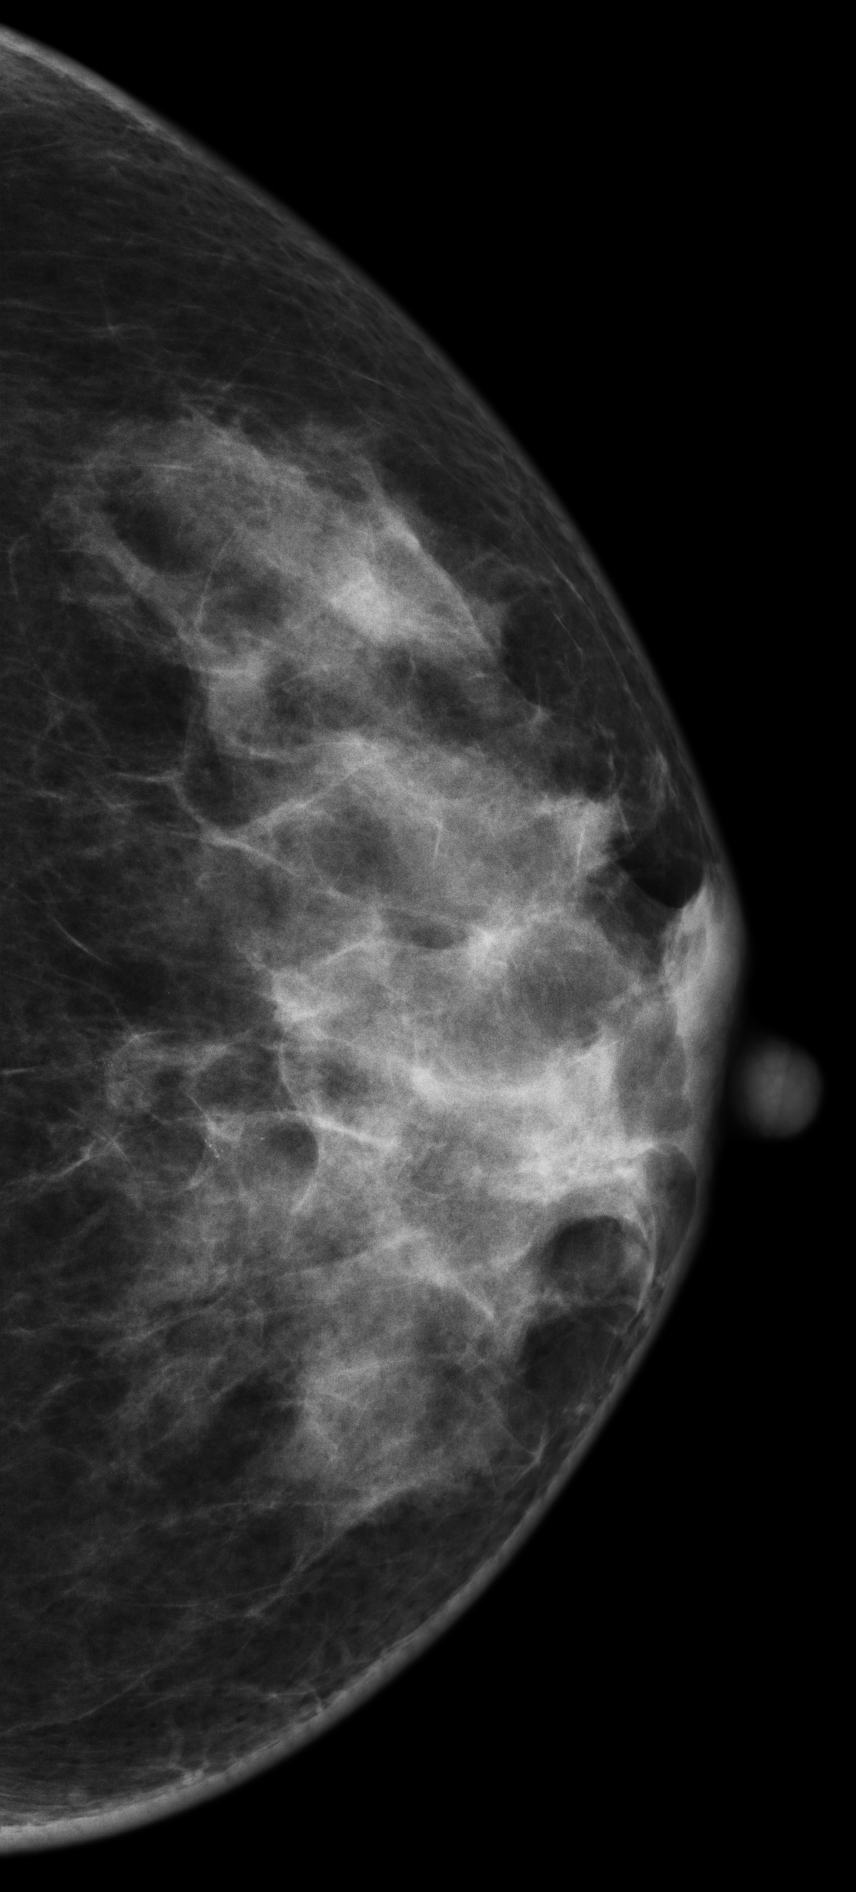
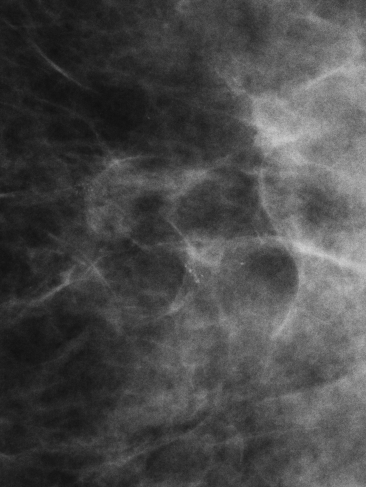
This is the CC view of the left breast.
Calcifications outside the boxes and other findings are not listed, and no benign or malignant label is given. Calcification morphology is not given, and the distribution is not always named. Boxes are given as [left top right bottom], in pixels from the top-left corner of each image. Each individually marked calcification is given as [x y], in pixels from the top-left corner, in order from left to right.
Marked in image 1: microcalcifications, at [67 1041 267 1165].
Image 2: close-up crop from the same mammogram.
Microcalcifications are marked in image 2 (one box): [47 166 247 290].
Individual microcalcifications marked in image 2 (10): [76 192], [79 184], [82 183], [87 184], [92 190], [186 266], [190 270], [197 281], [202 275], [241 263].